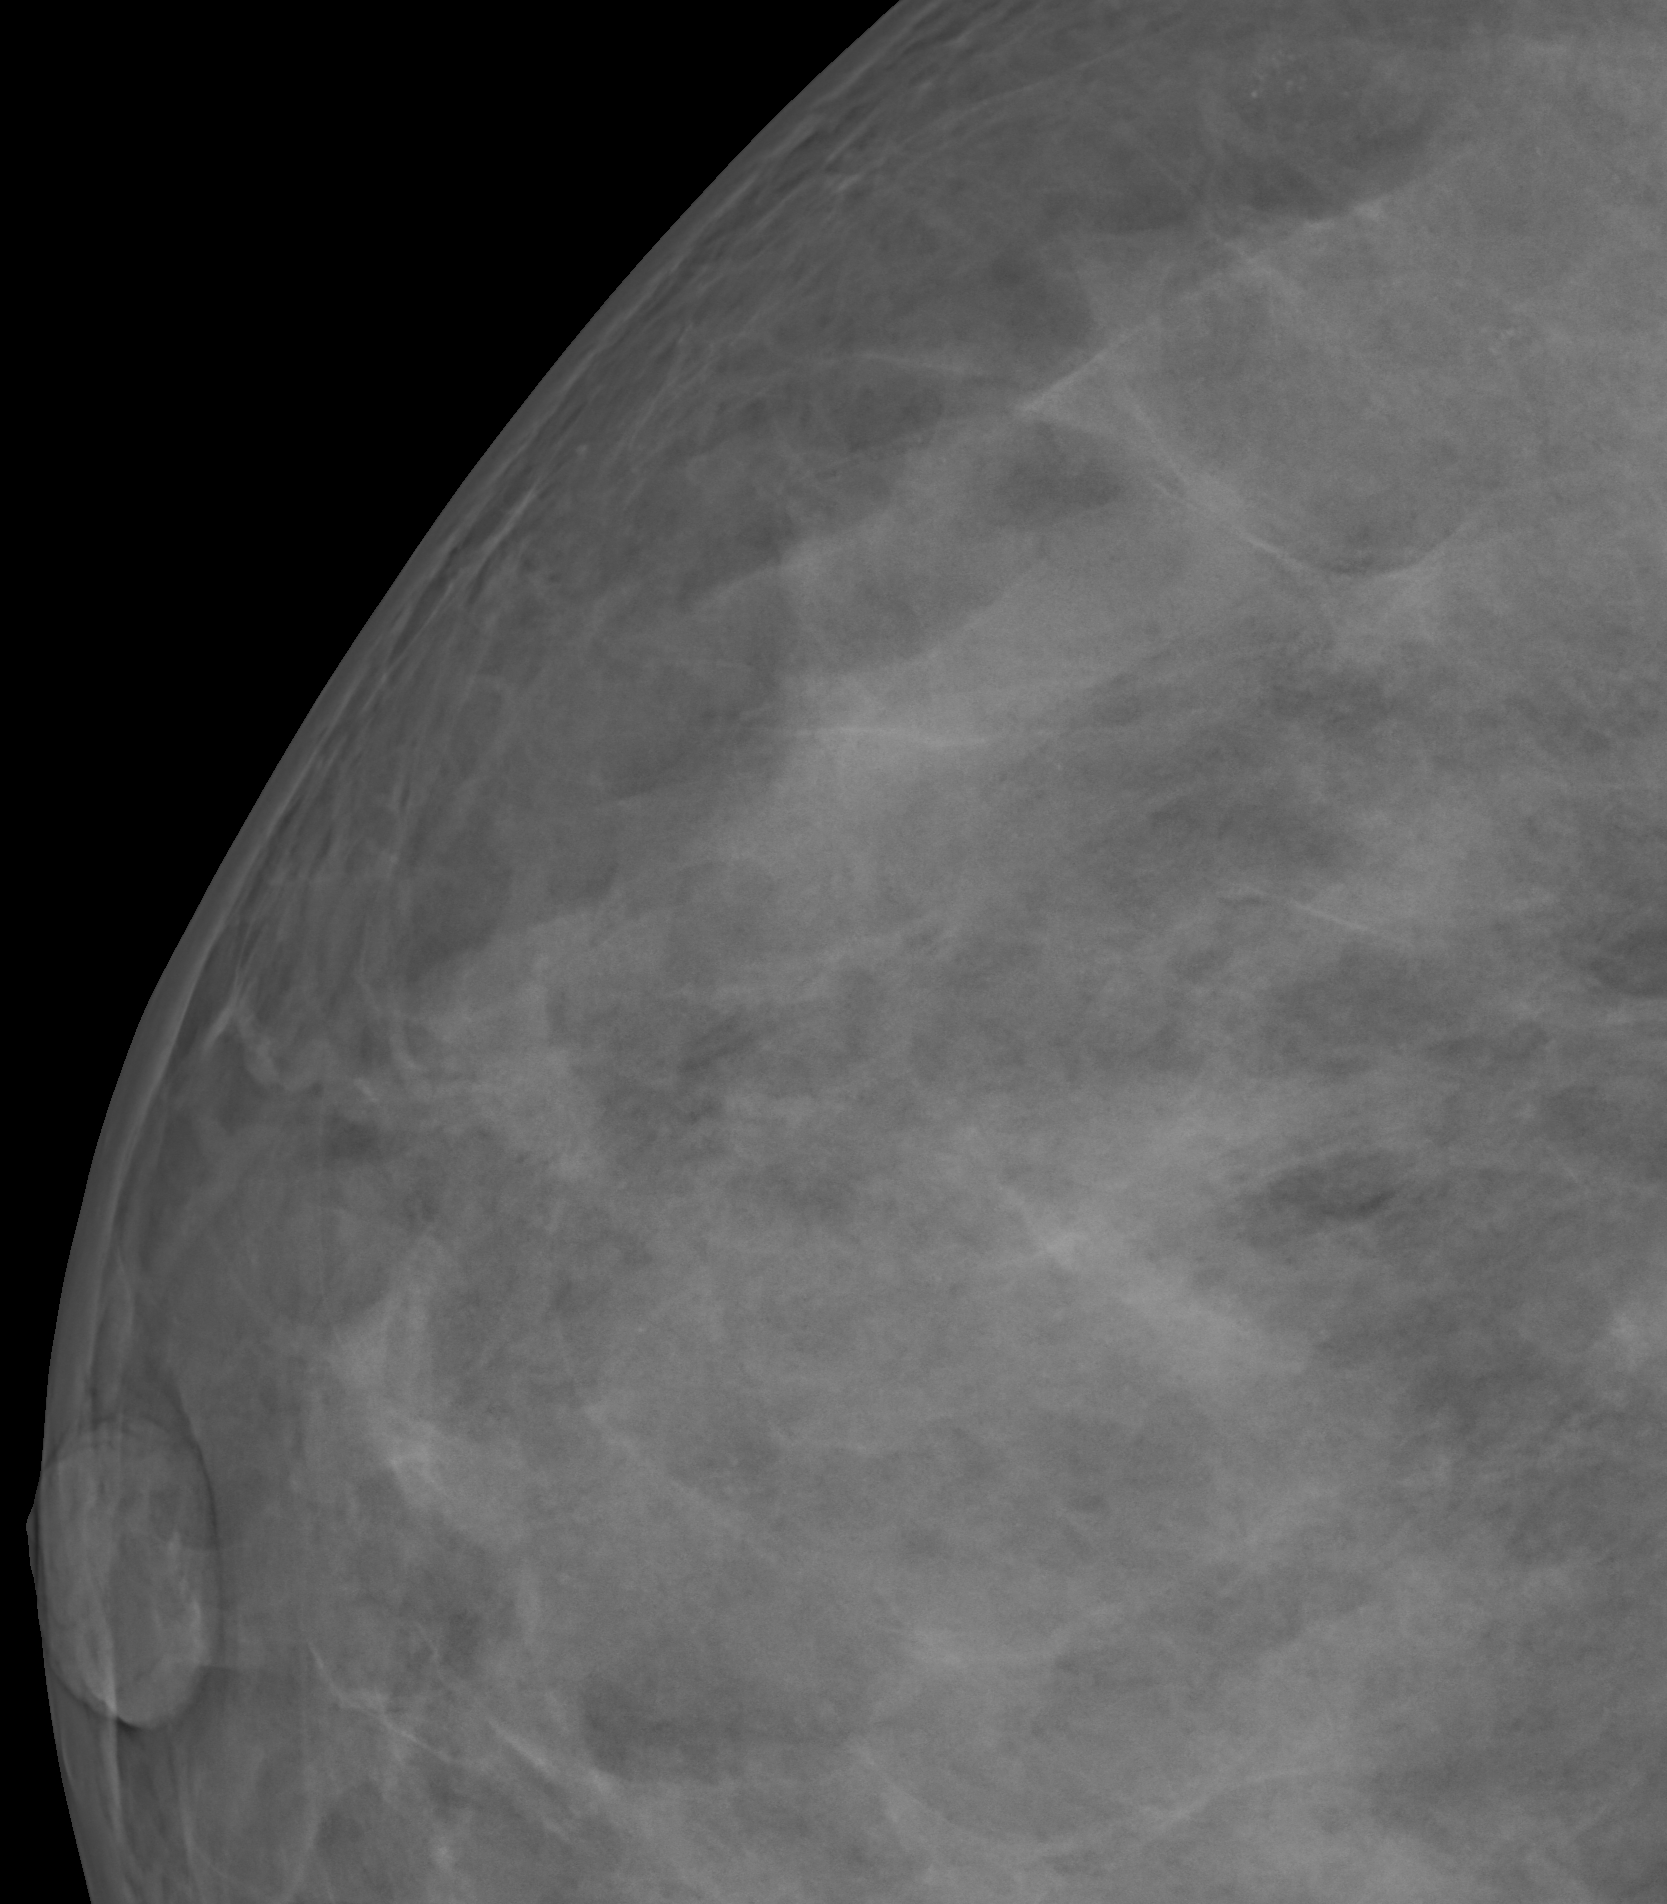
Part of a mammogram, cropped from the full view.
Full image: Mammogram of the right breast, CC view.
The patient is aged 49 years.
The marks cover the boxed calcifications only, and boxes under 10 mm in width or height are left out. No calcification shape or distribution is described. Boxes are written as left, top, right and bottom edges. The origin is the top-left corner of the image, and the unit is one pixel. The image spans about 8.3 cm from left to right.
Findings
Microcalcifications are marked (one box): (left=1043, top=87, right=1667, bottom=1174).
The box measures about 31 x 54 mm (width x height).